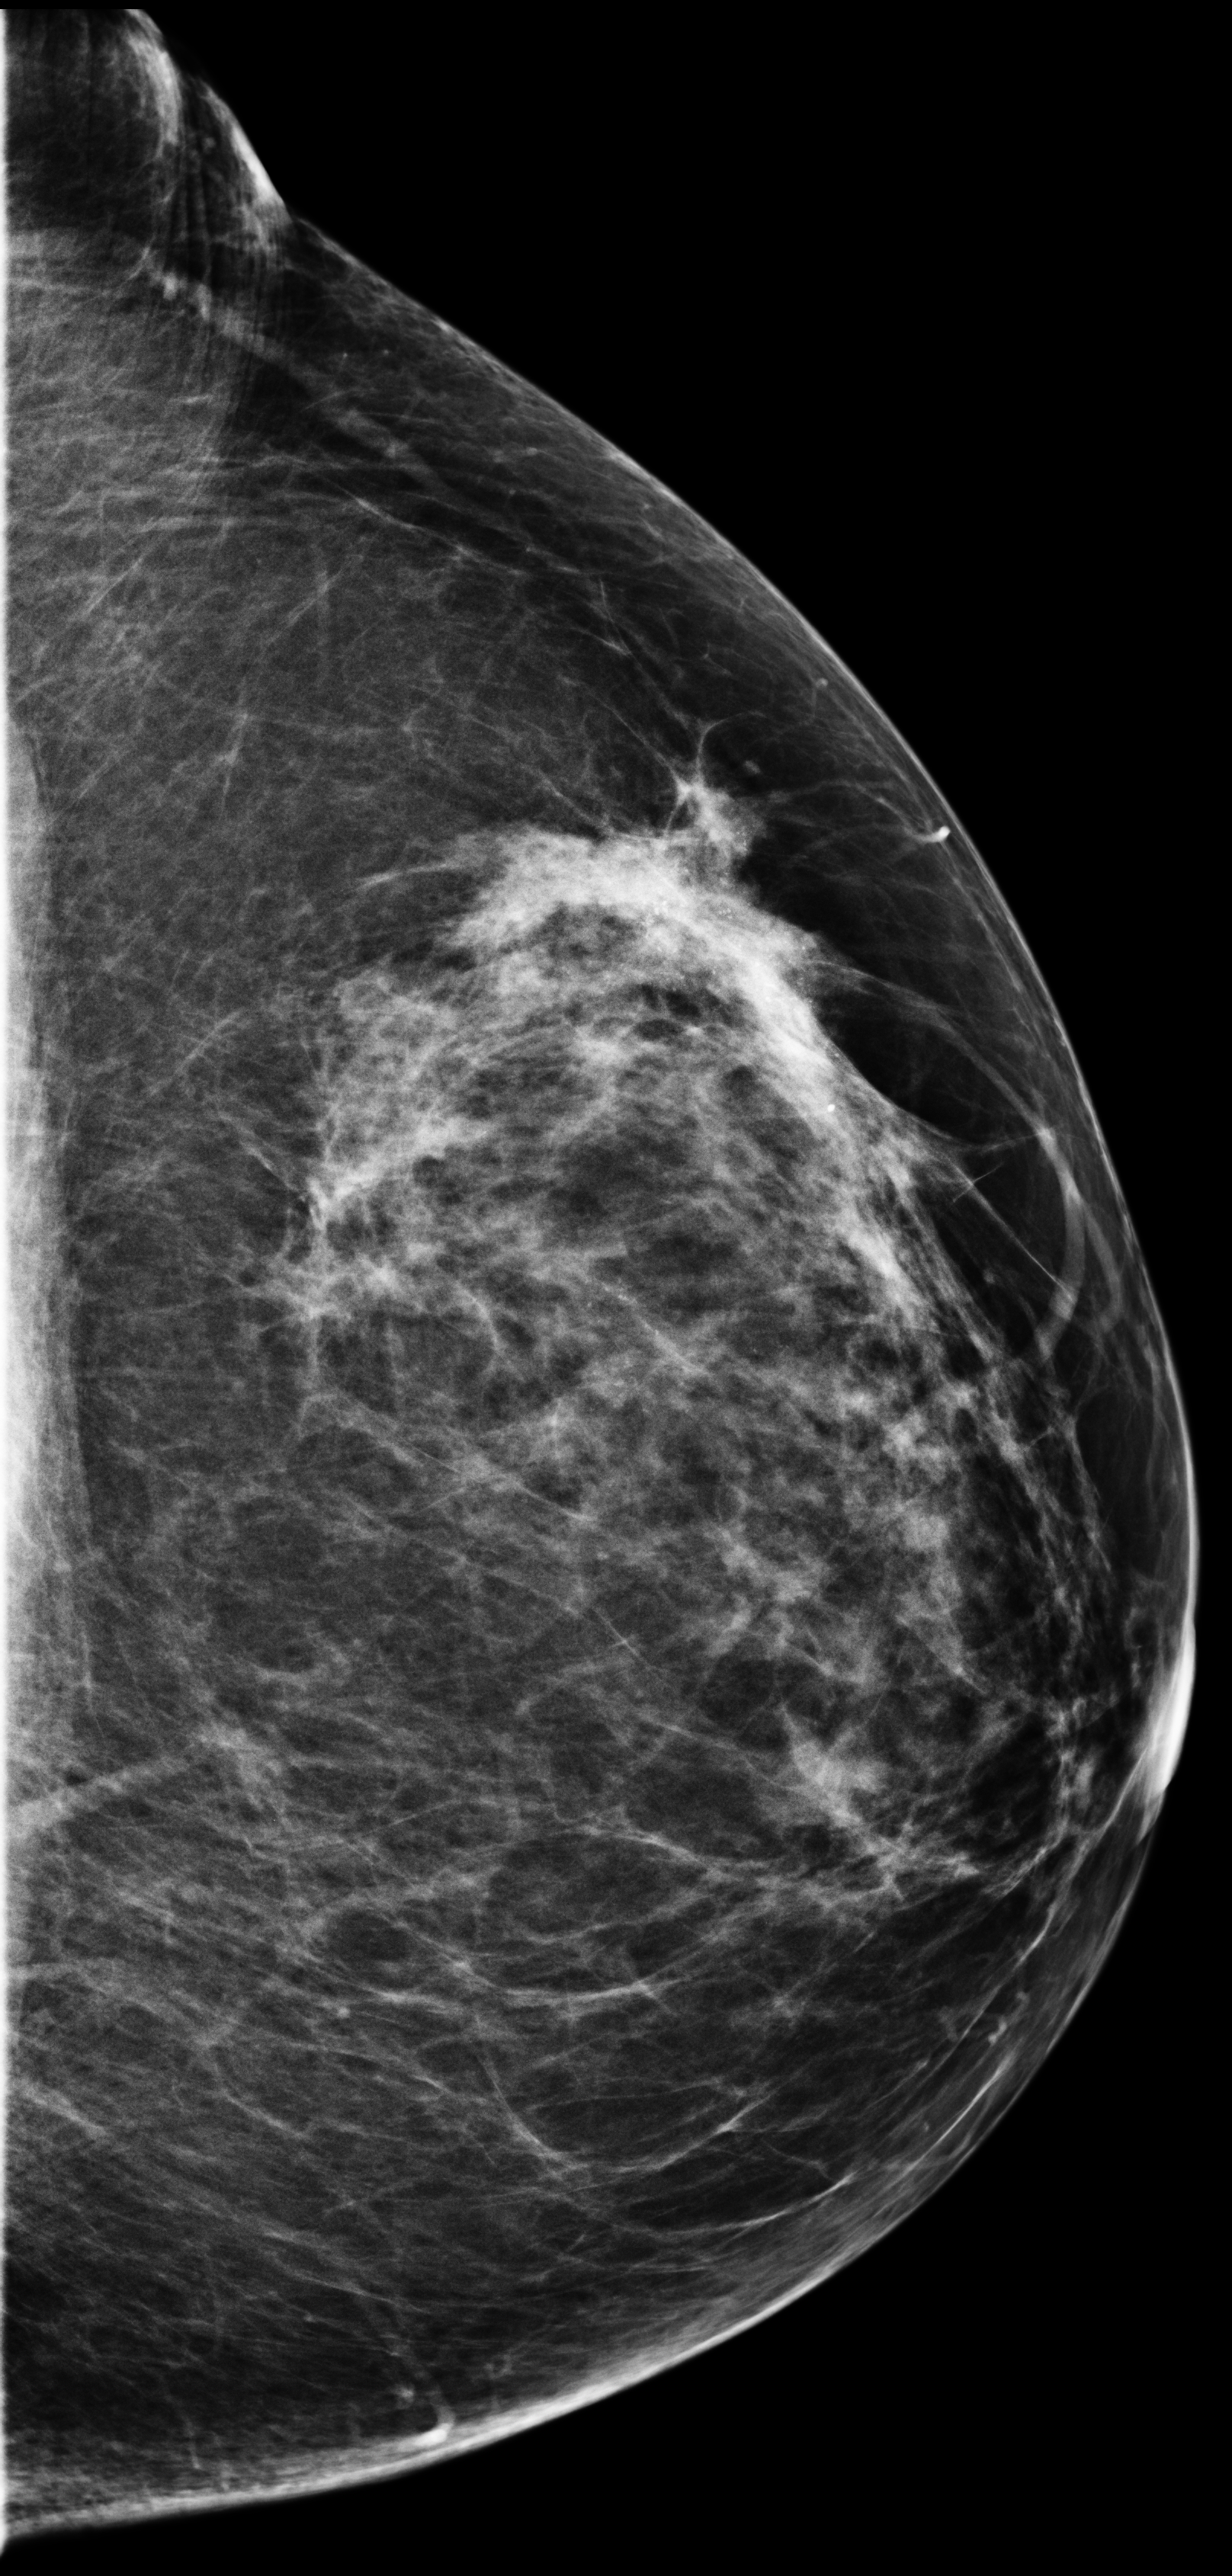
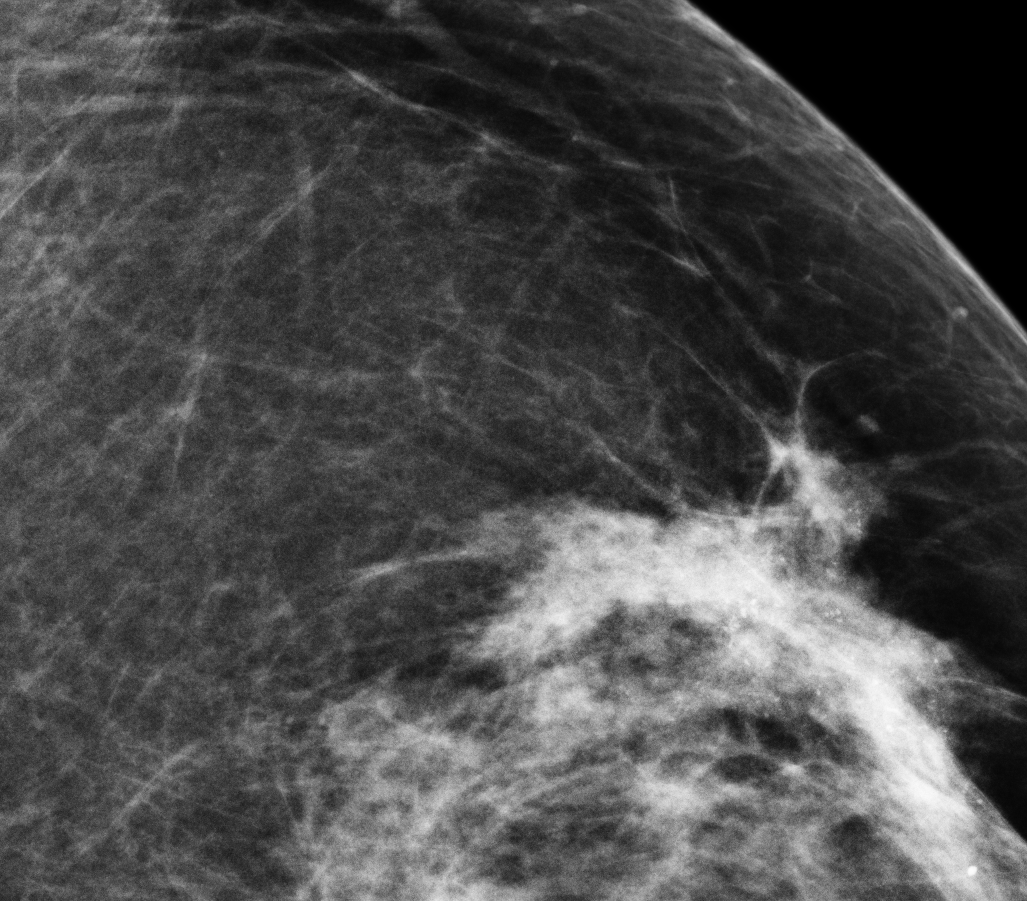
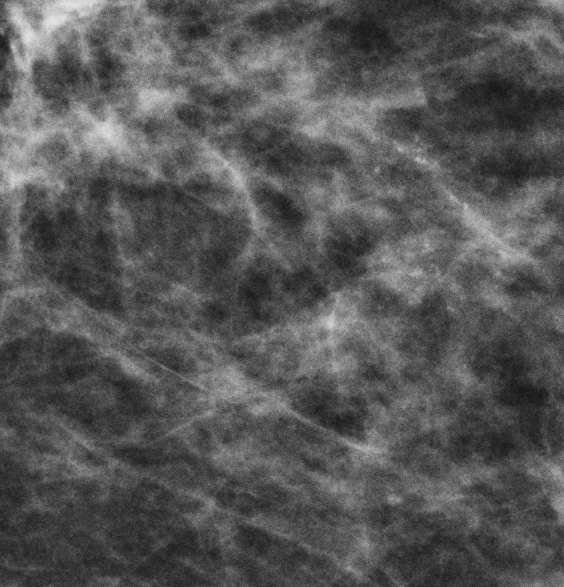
Examination: mammography. Left breast, CC view.
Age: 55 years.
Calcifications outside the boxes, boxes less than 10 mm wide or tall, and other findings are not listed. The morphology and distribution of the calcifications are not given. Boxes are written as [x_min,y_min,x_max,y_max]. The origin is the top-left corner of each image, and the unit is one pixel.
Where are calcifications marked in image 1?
In image 1, two boxes mark calcifications, at [511,790,841,1094] and [563,1265,699,1420].
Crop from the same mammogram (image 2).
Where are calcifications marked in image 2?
The radiologists marked calcifications in image 2: [552,454,985,852].
Image 2 contains the first of the boxes listed for image 1.
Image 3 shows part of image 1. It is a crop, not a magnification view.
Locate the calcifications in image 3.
The marked calcifications lie within [342,118,521,321] in image 3.
Image 3 contains the second of the boxes listed for image 1.